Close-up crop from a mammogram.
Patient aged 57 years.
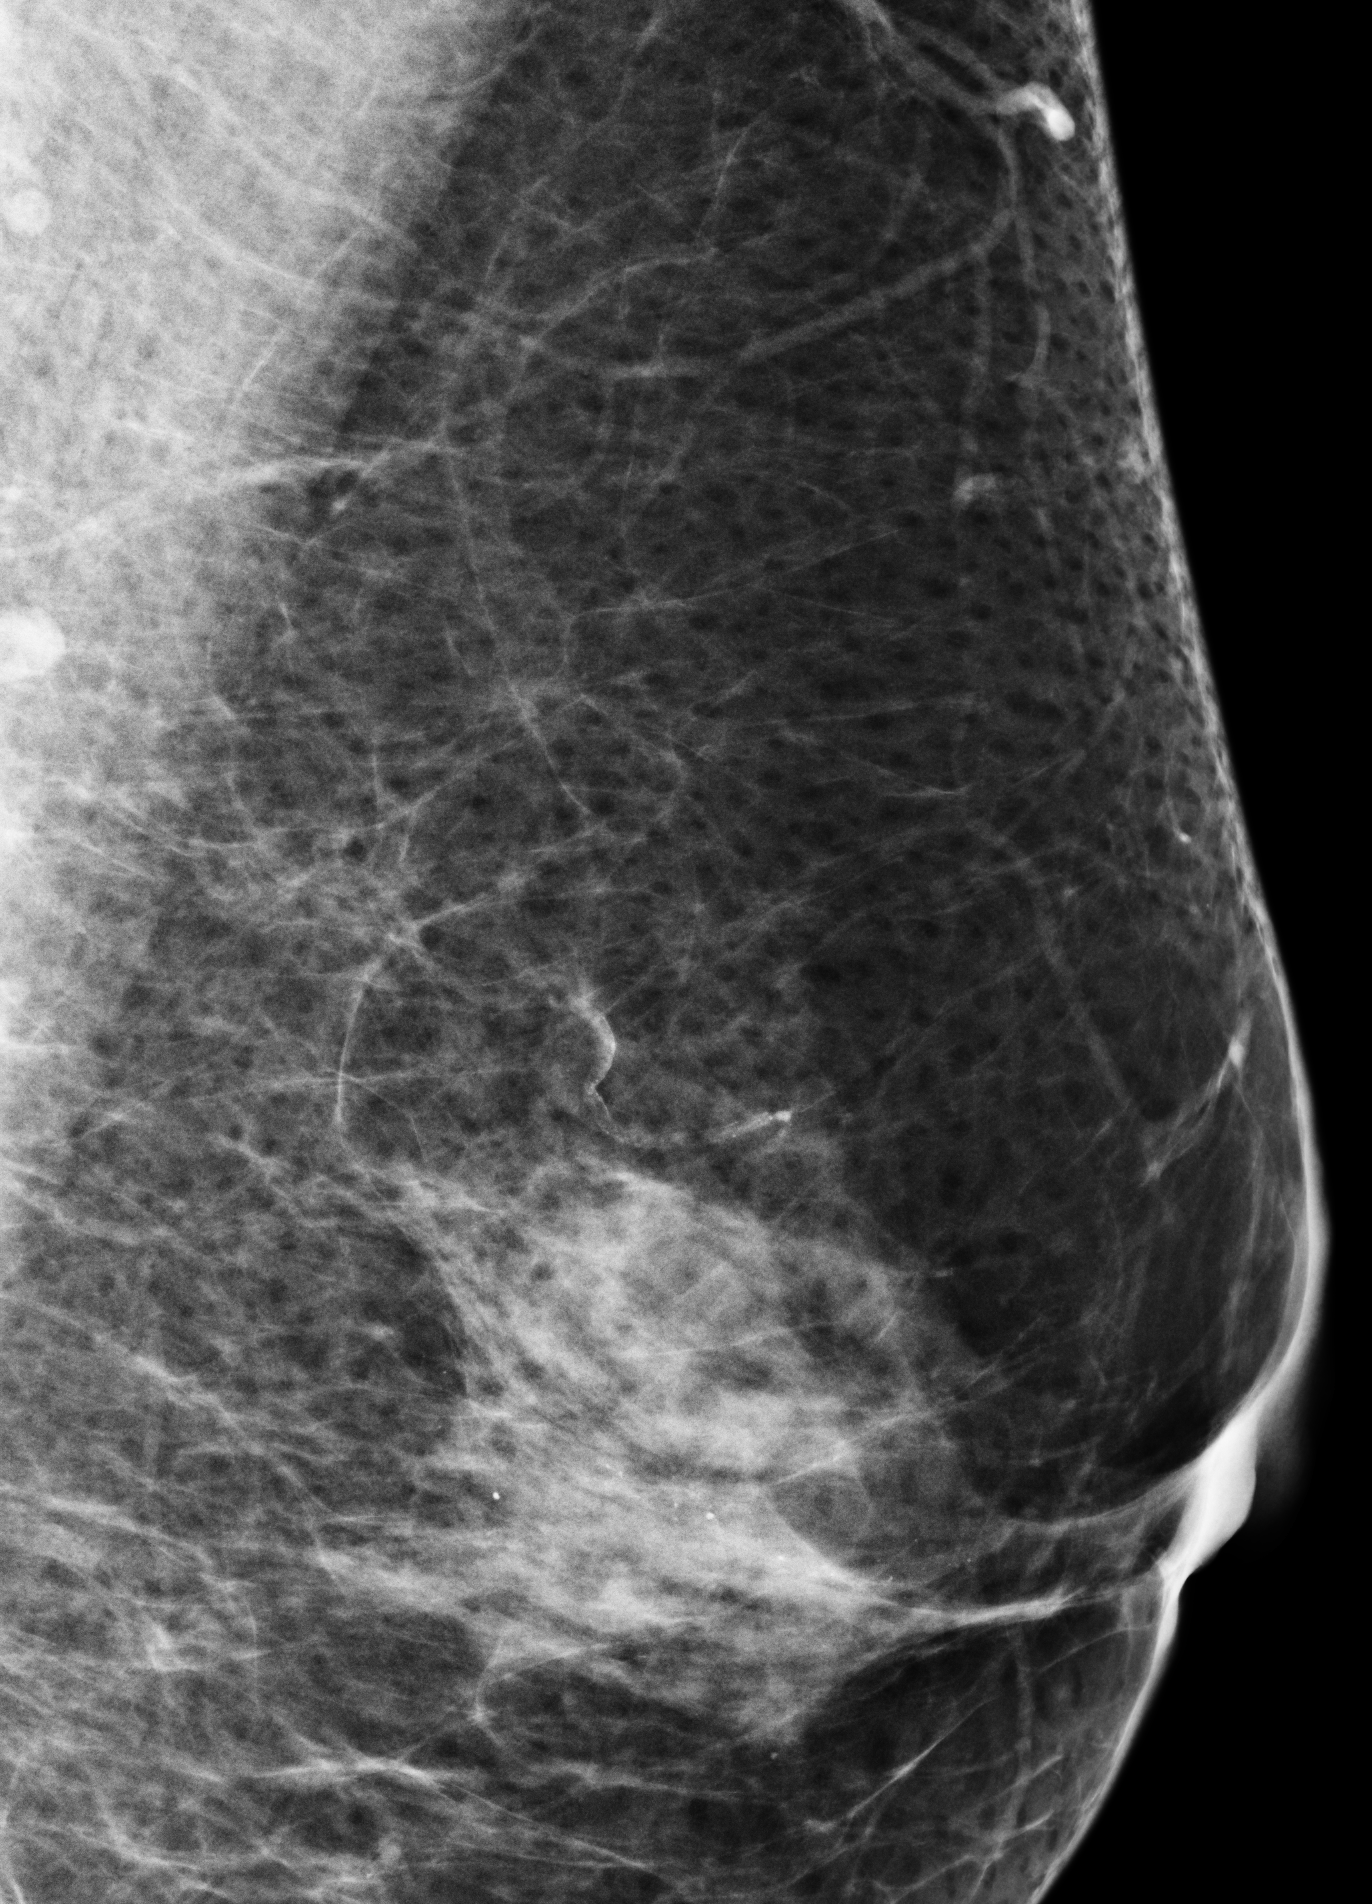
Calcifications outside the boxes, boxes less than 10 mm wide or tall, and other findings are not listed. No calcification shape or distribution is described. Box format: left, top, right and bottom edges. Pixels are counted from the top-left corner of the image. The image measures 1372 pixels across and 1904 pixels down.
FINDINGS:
The radiologists marked microcalcifications: (left=401, top=1345, right=1066, bottom=1621).